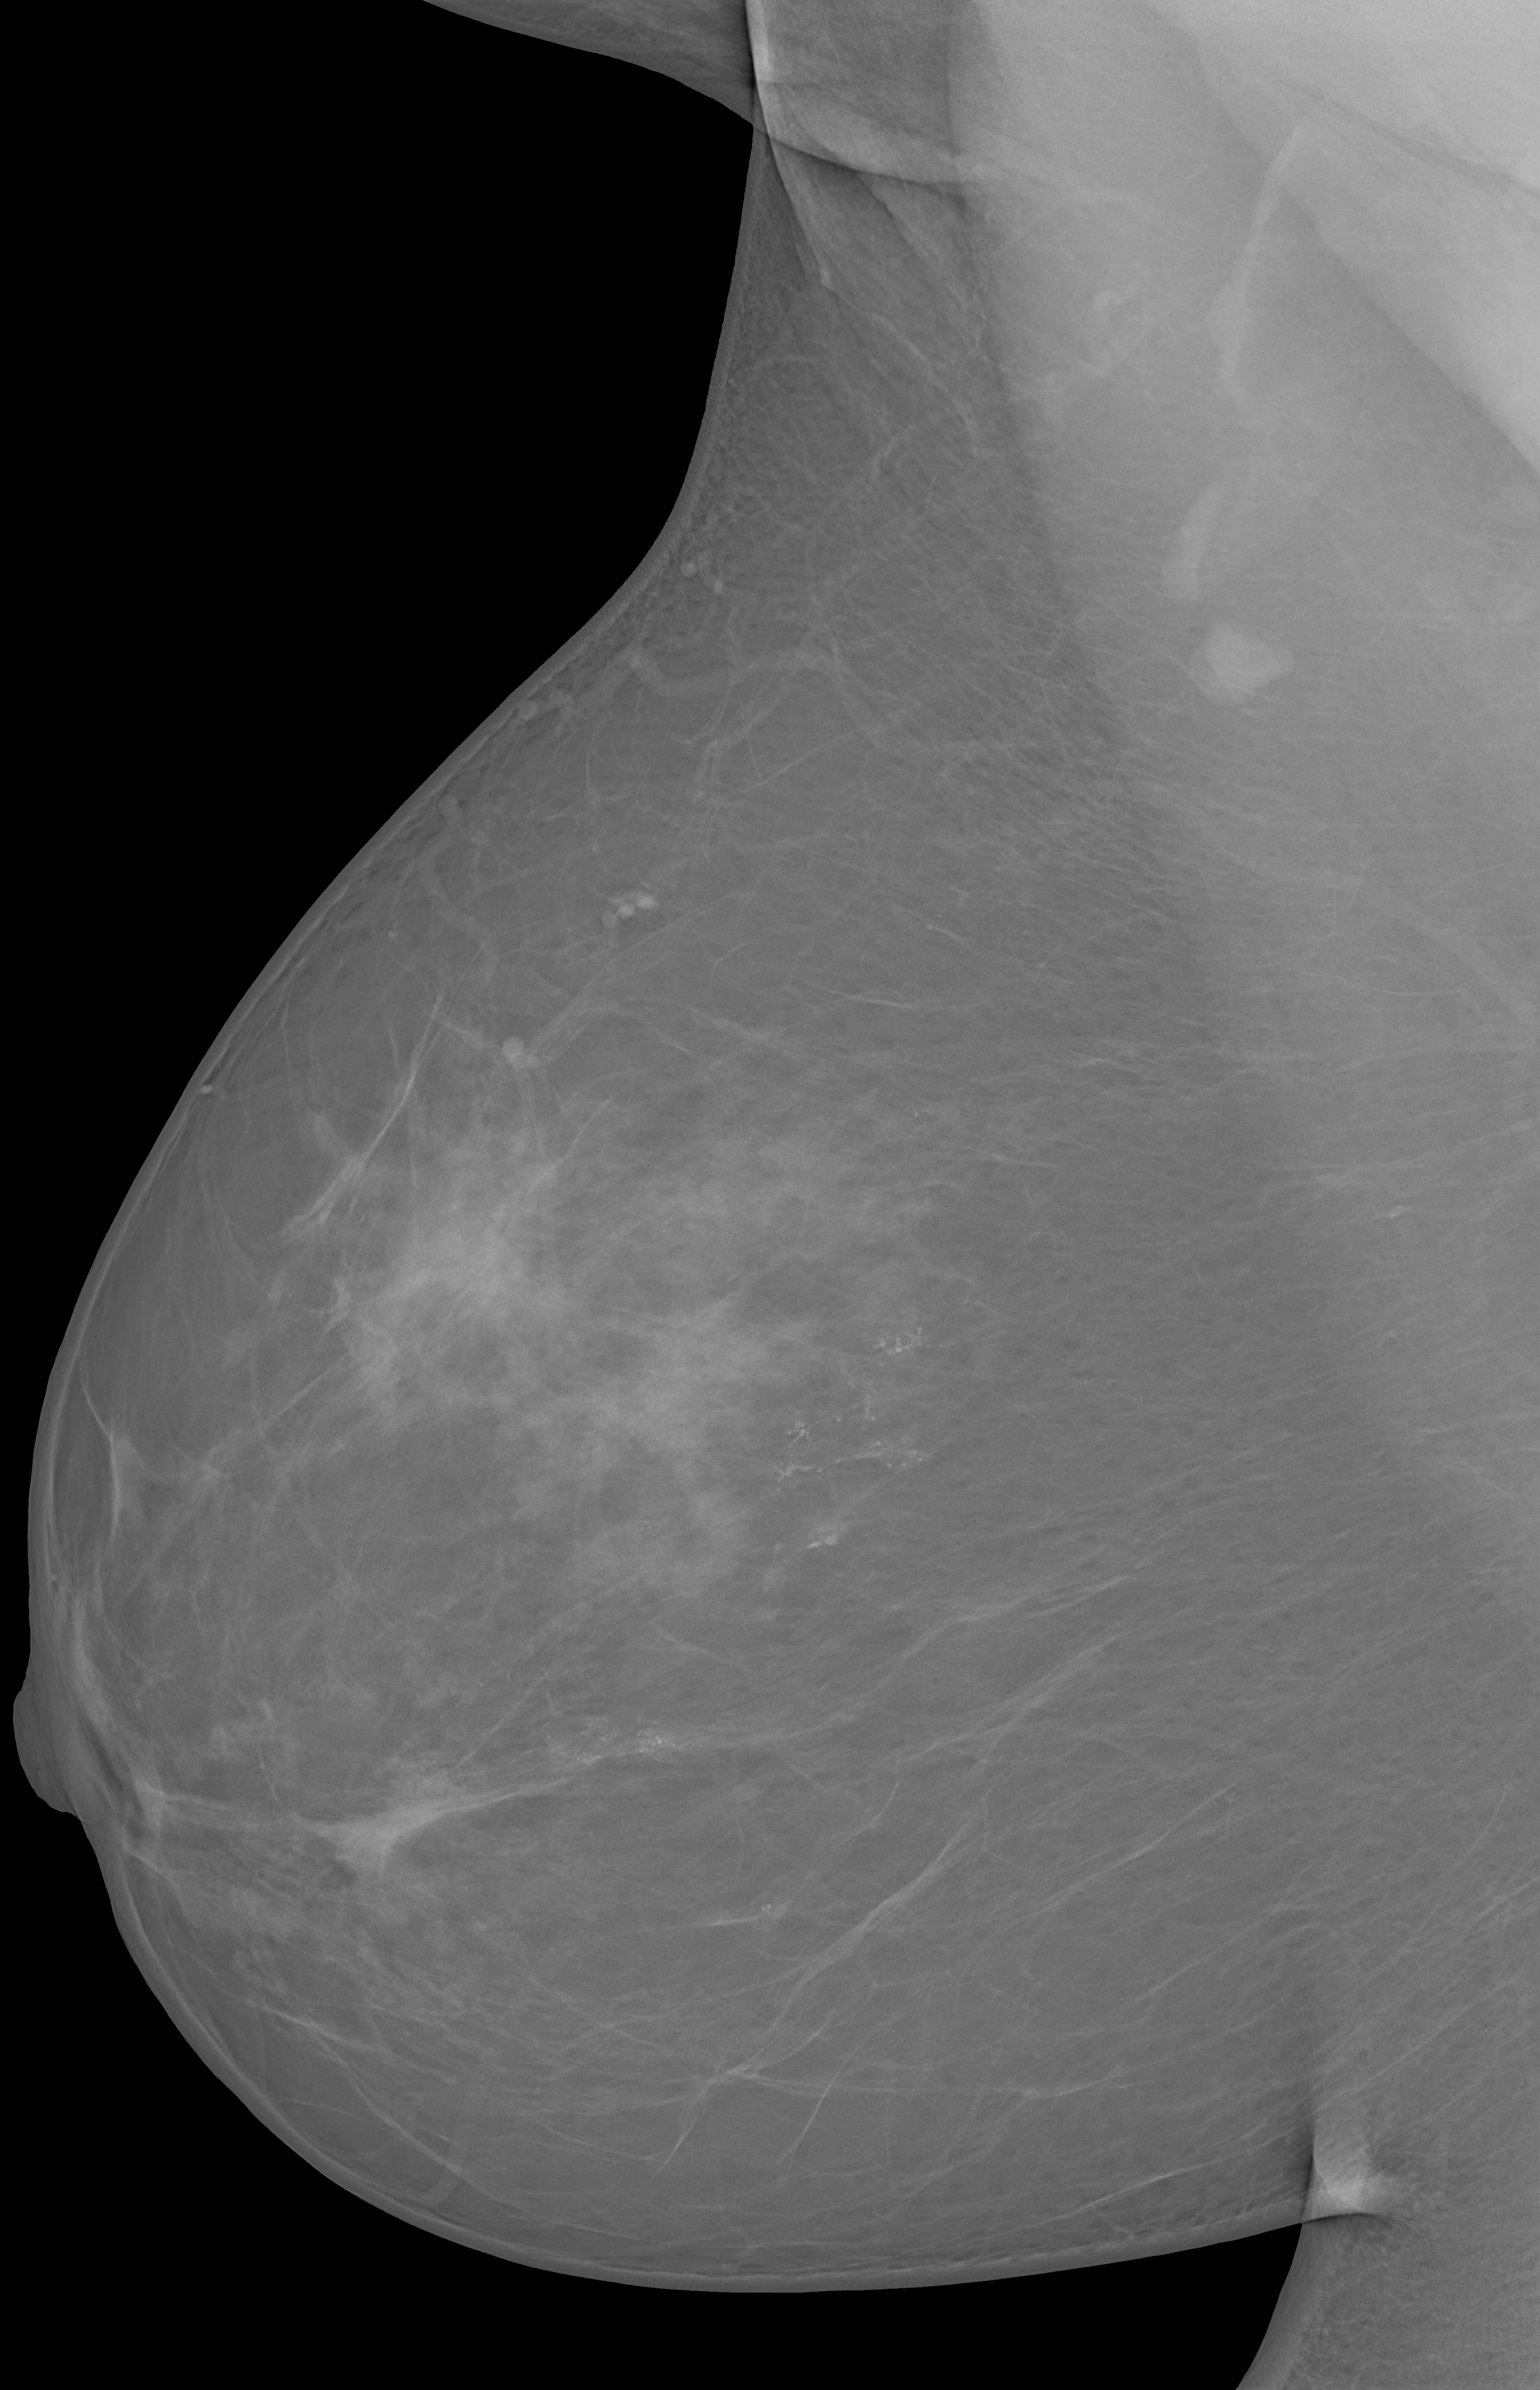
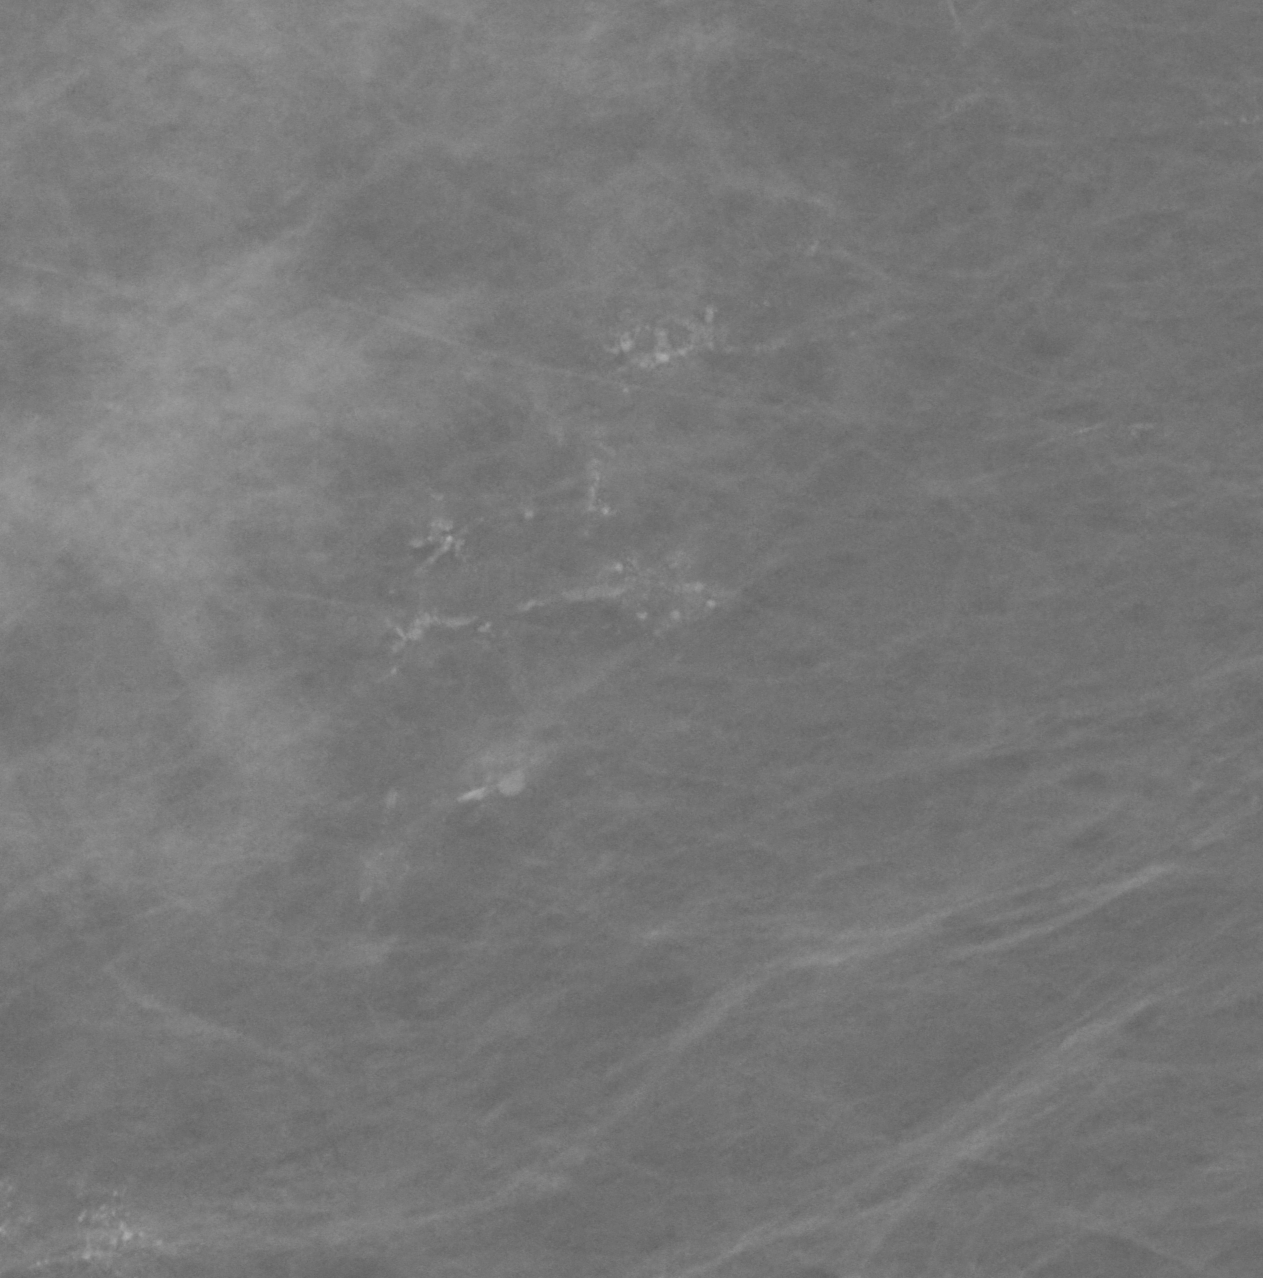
Digital mammography, right breast, mediolateral oblique (MLO) projection.
The image comes from a Philips system.
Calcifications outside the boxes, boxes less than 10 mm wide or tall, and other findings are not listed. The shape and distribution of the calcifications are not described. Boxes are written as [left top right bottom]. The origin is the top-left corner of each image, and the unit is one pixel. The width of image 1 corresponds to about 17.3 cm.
Marked microcalcifications in image 1: [757 1325 938 1601]
Box size (width x height): about 20 x 31 mm
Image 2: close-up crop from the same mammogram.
Marked microcalcifications in image 2: [346 302 751 921]